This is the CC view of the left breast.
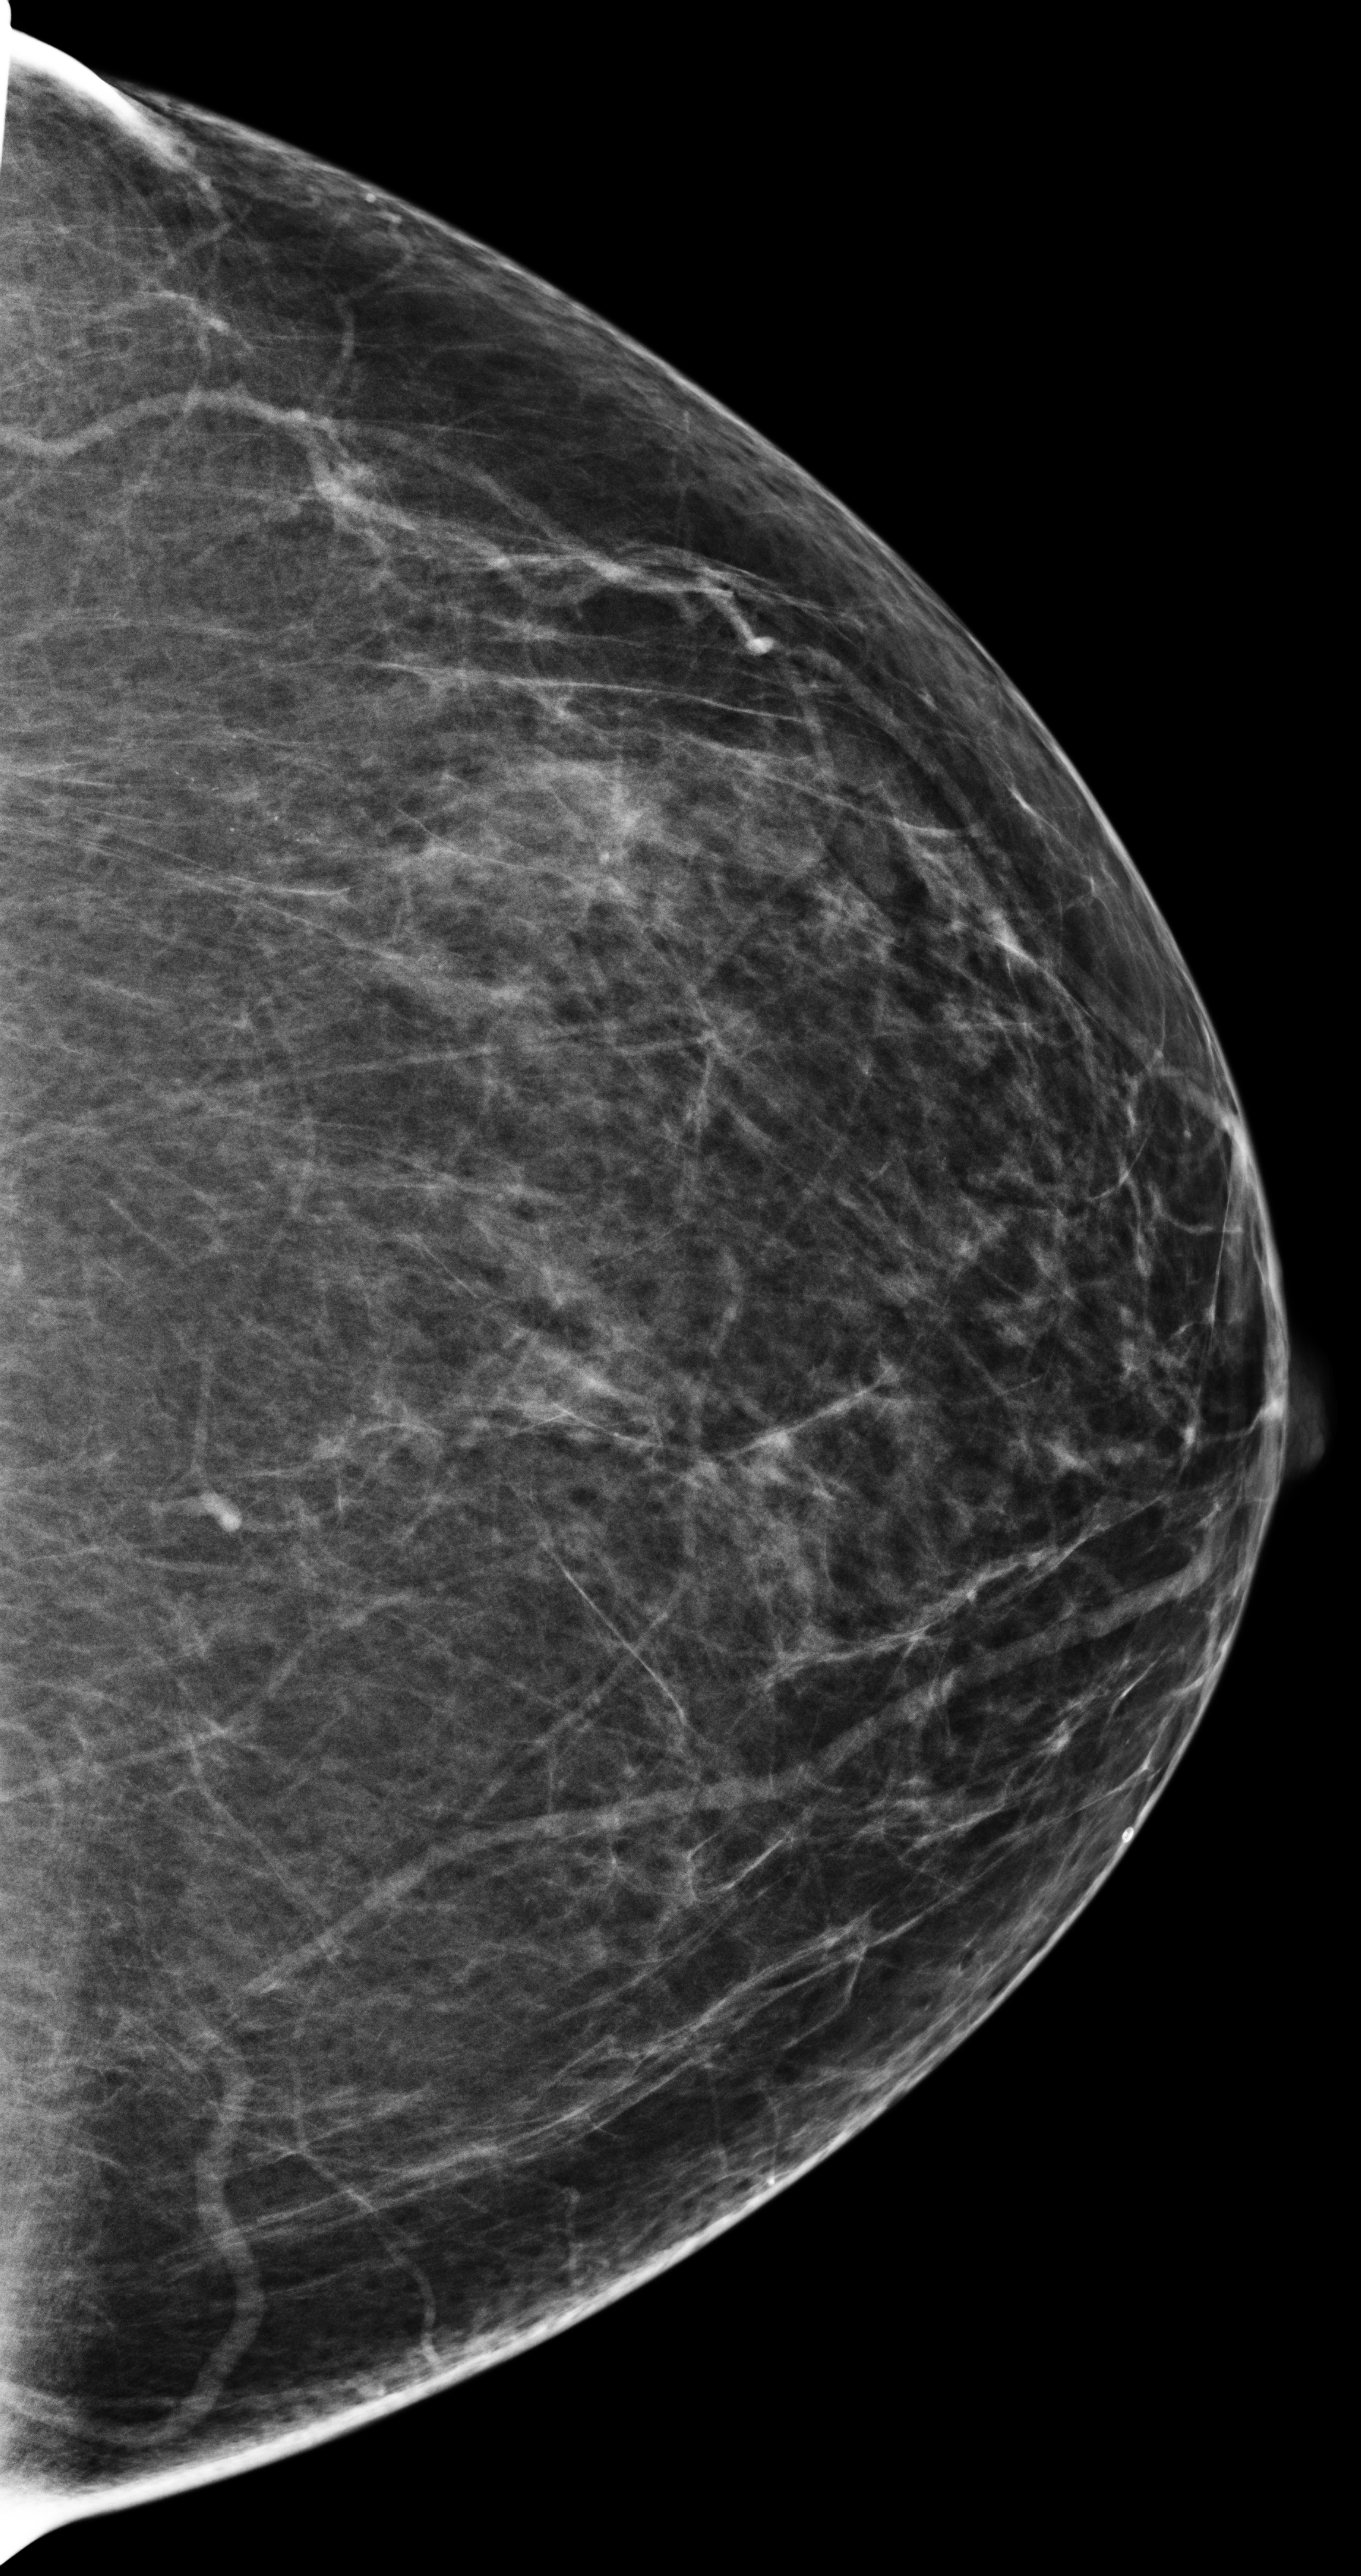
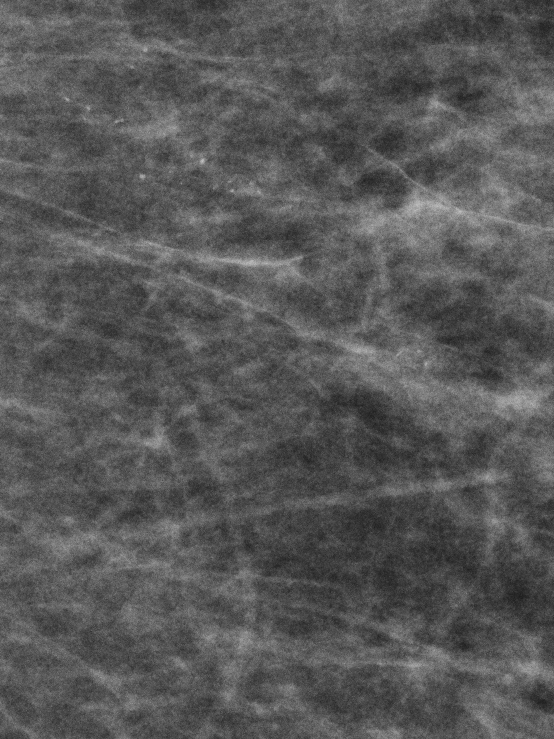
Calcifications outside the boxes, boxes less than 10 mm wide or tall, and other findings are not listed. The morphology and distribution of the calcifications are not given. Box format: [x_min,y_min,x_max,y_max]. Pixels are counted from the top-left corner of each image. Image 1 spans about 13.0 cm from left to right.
{"image": 1, "finding": "microcalcifications", "boxes": [[155,749,348,880]], "box_sizes": ["18 x 13 mm"]}
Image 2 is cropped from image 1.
{"image": 2, "finding": "microcalcifications", "boxes": [[37,66,300,245]]}